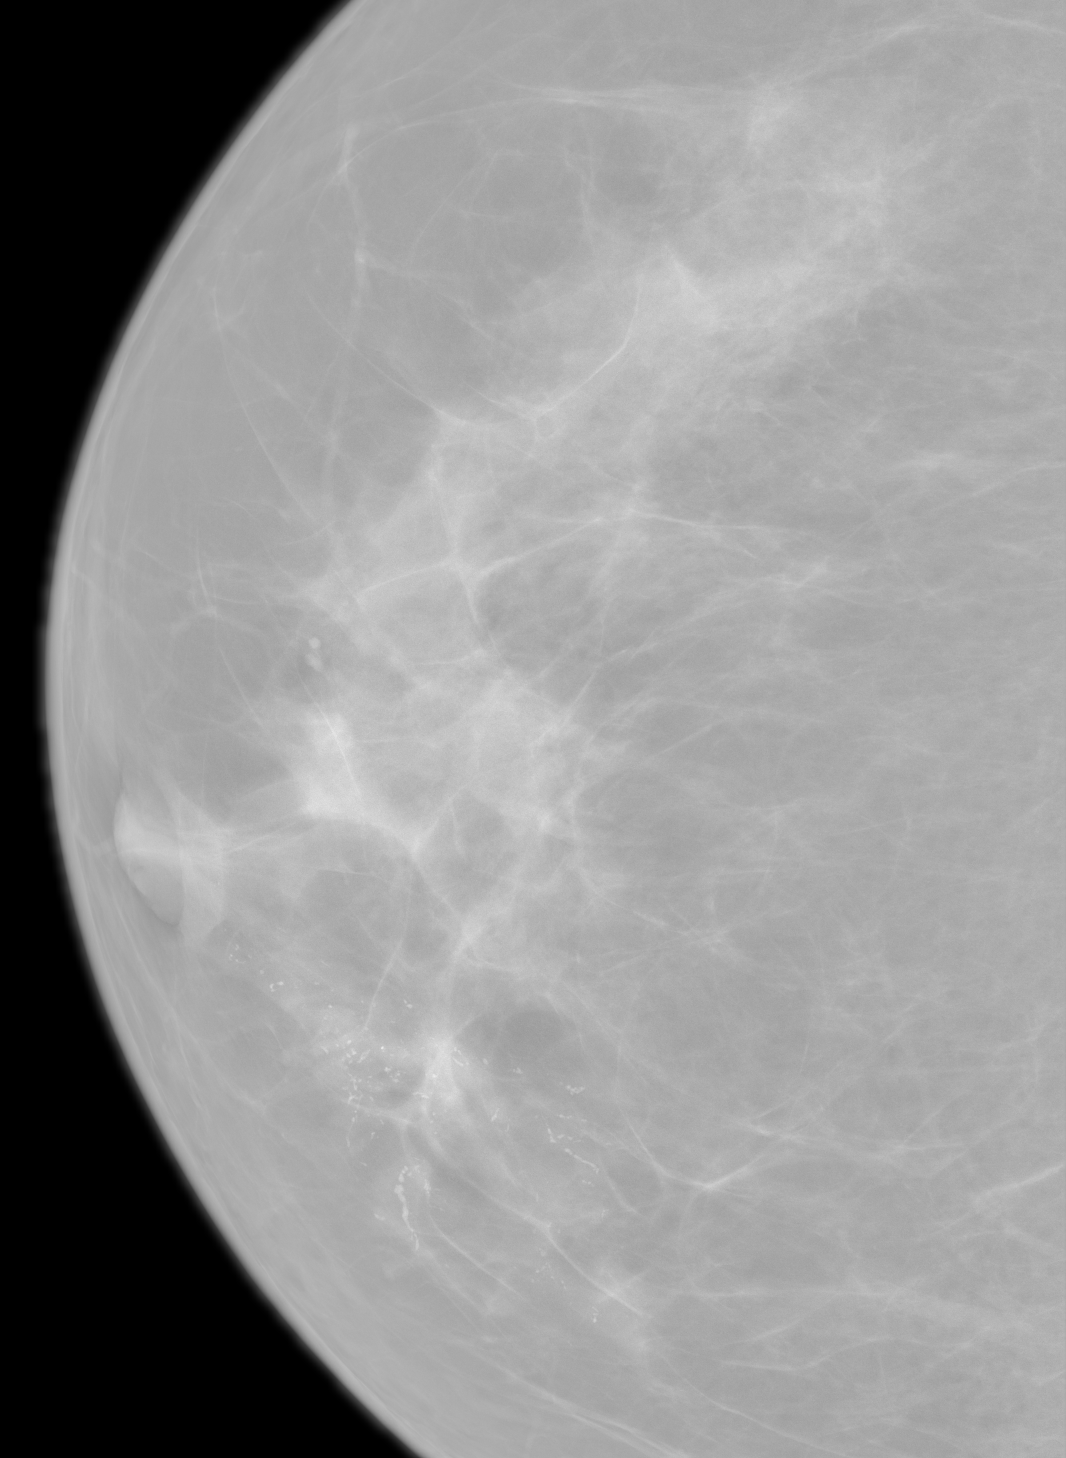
This image is cropped from a mammogram.
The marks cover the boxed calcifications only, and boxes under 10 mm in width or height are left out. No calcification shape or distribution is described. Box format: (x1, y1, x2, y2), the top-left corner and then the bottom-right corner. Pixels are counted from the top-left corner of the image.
Calcifications are marked (one box): (197, 926, 673, 1346).